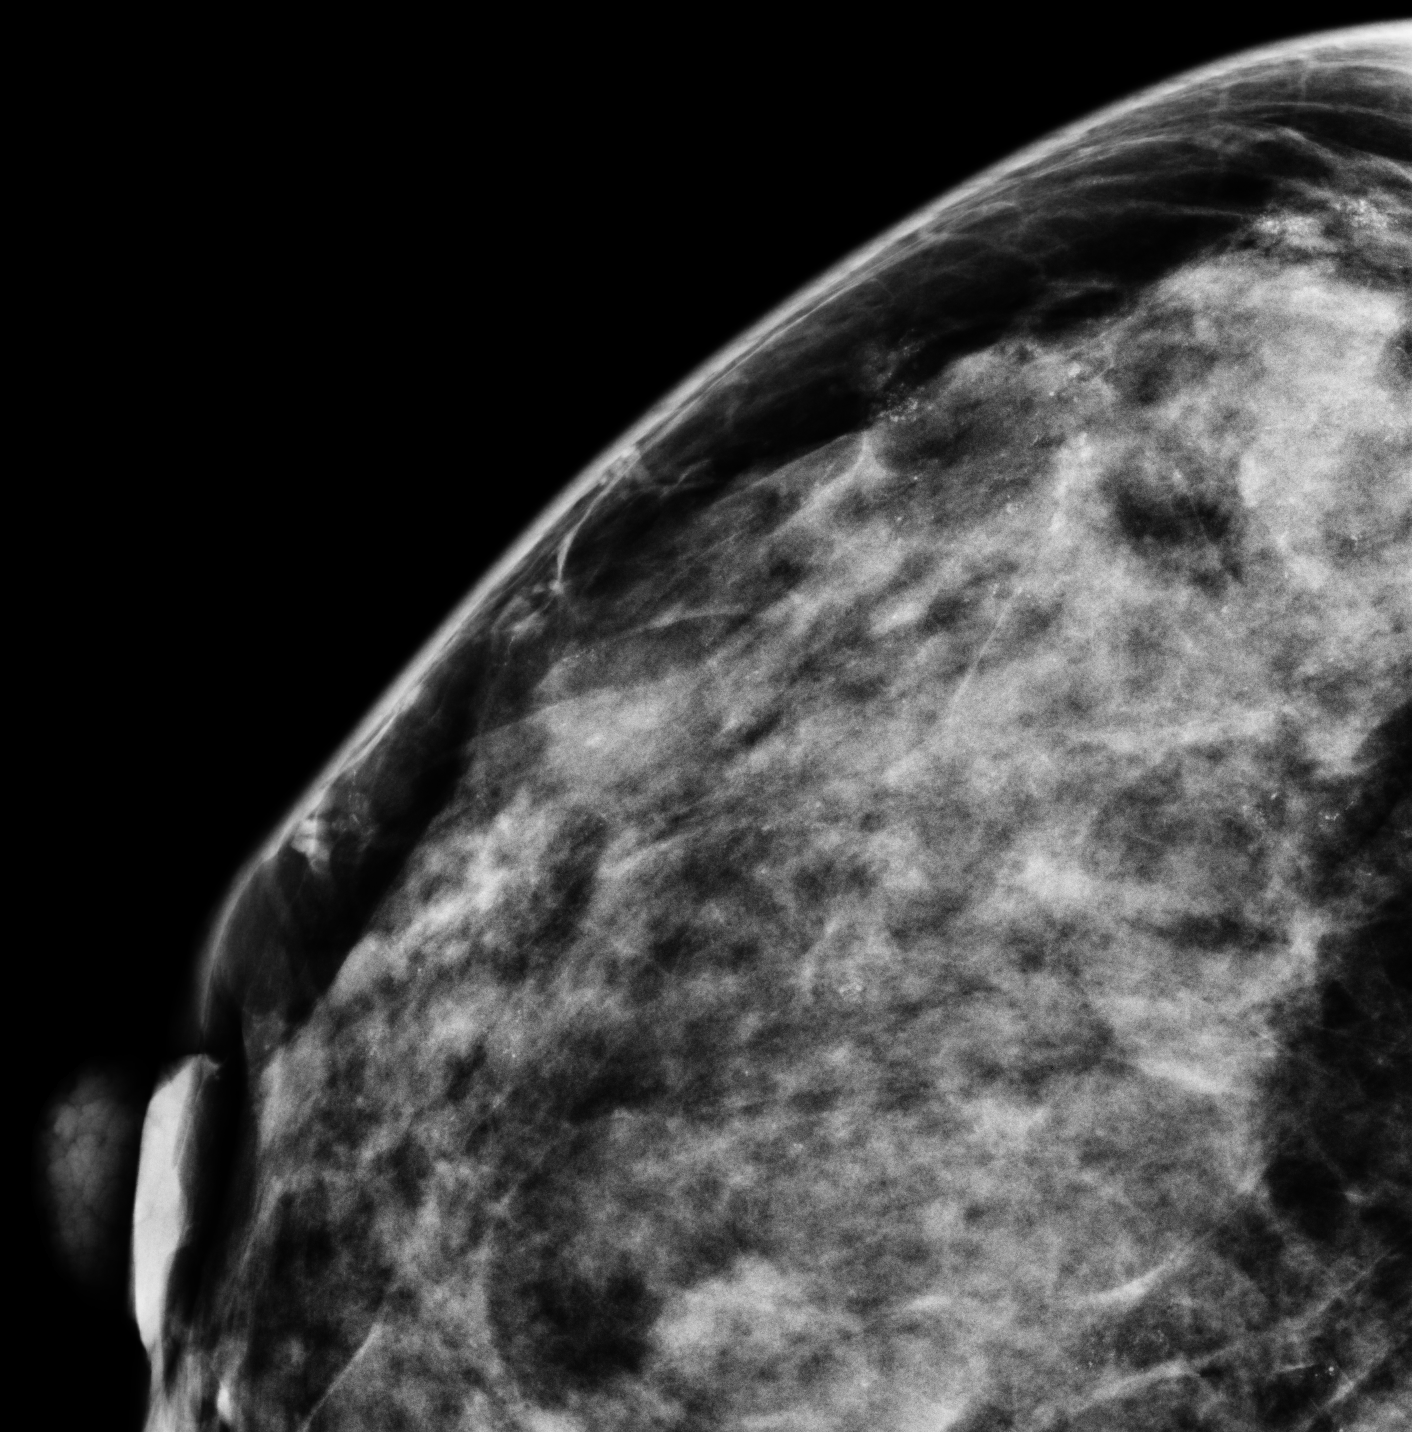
Close-up crop from a mammogram.
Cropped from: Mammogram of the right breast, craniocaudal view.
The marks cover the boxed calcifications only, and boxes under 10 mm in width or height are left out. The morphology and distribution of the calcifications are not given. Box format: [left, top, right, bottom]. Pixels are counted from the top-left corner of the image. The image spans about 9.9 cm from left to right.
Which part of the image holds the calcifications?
The radiologists marked calcifications: [883, 174, 1395, 655].
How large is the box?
The box measures about 36 x 34 mm (width x height).